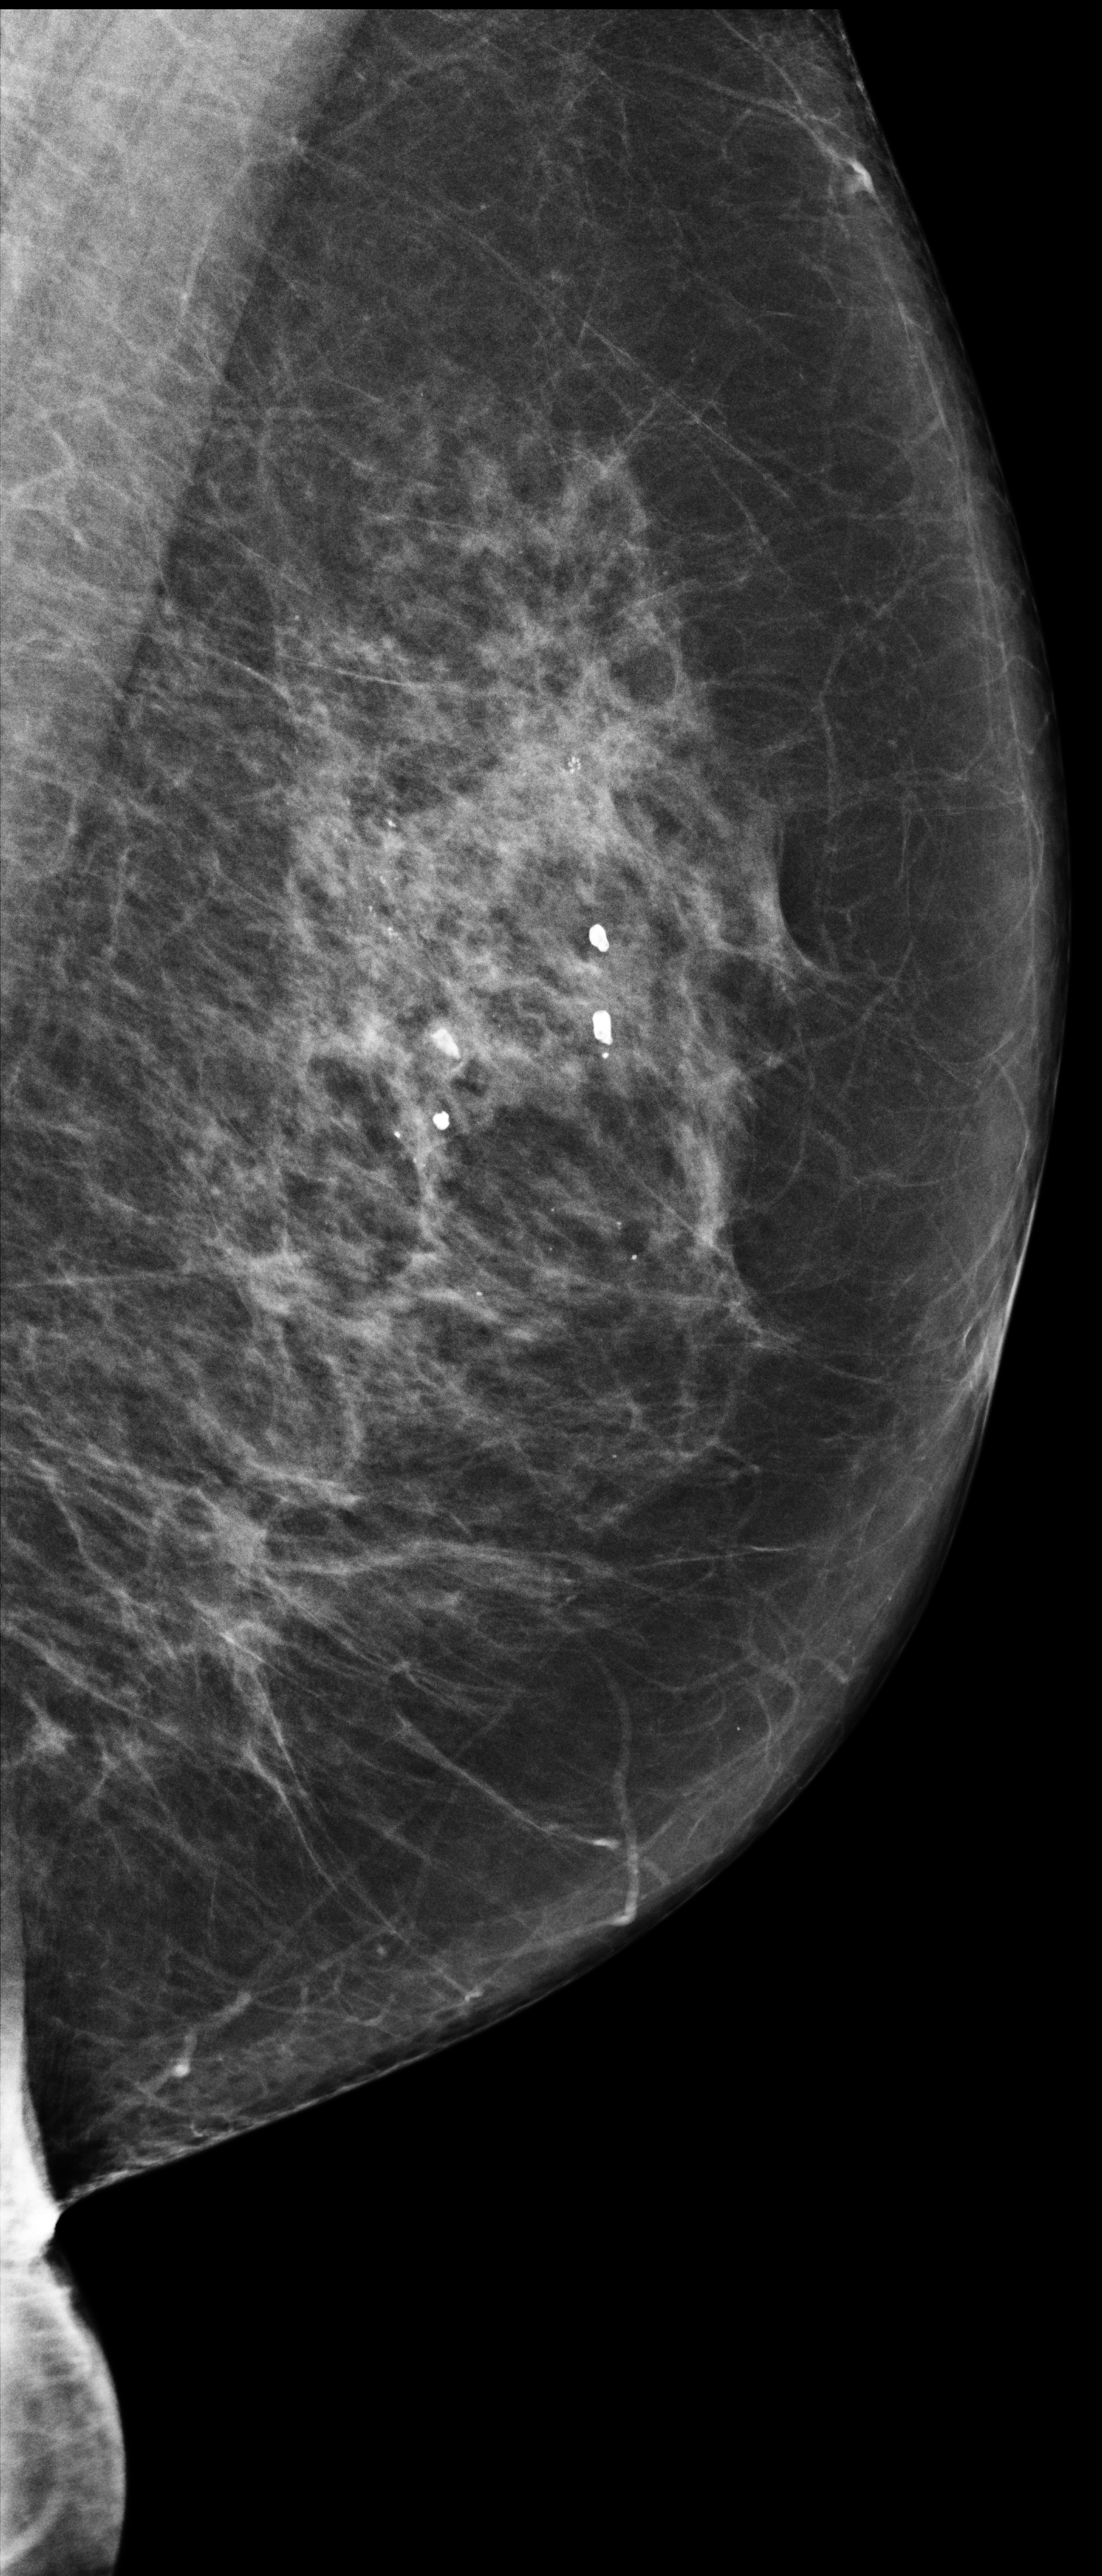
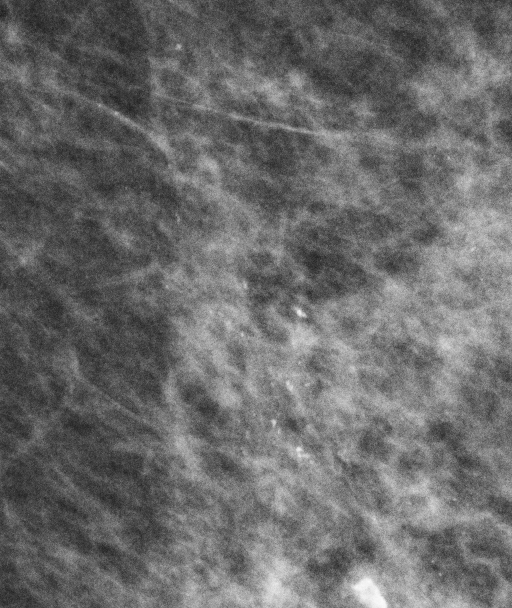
Digital mammography, left breast, mediolateral oblique (MLO) projection.
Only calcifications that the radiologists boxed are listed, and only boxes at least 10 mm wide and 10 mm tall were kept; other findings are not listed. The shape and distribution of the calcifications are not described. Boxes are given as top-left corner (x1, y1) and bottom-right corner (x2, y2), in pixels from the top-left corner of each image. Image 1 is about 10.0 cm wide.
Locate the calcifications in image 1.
Marked in image 1: calcifications, at {"x1": 290, "y1": 799, "x2": 452, "y2": 961}.
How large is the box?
Size of the box: about 15 x 15 mm (width x height).
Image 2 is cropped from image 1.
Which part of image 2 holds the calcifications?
In image 2, the box around the marked calcifications lies at {"x1": 170, "y1": 281, "x2": 379, "y2": 490}.